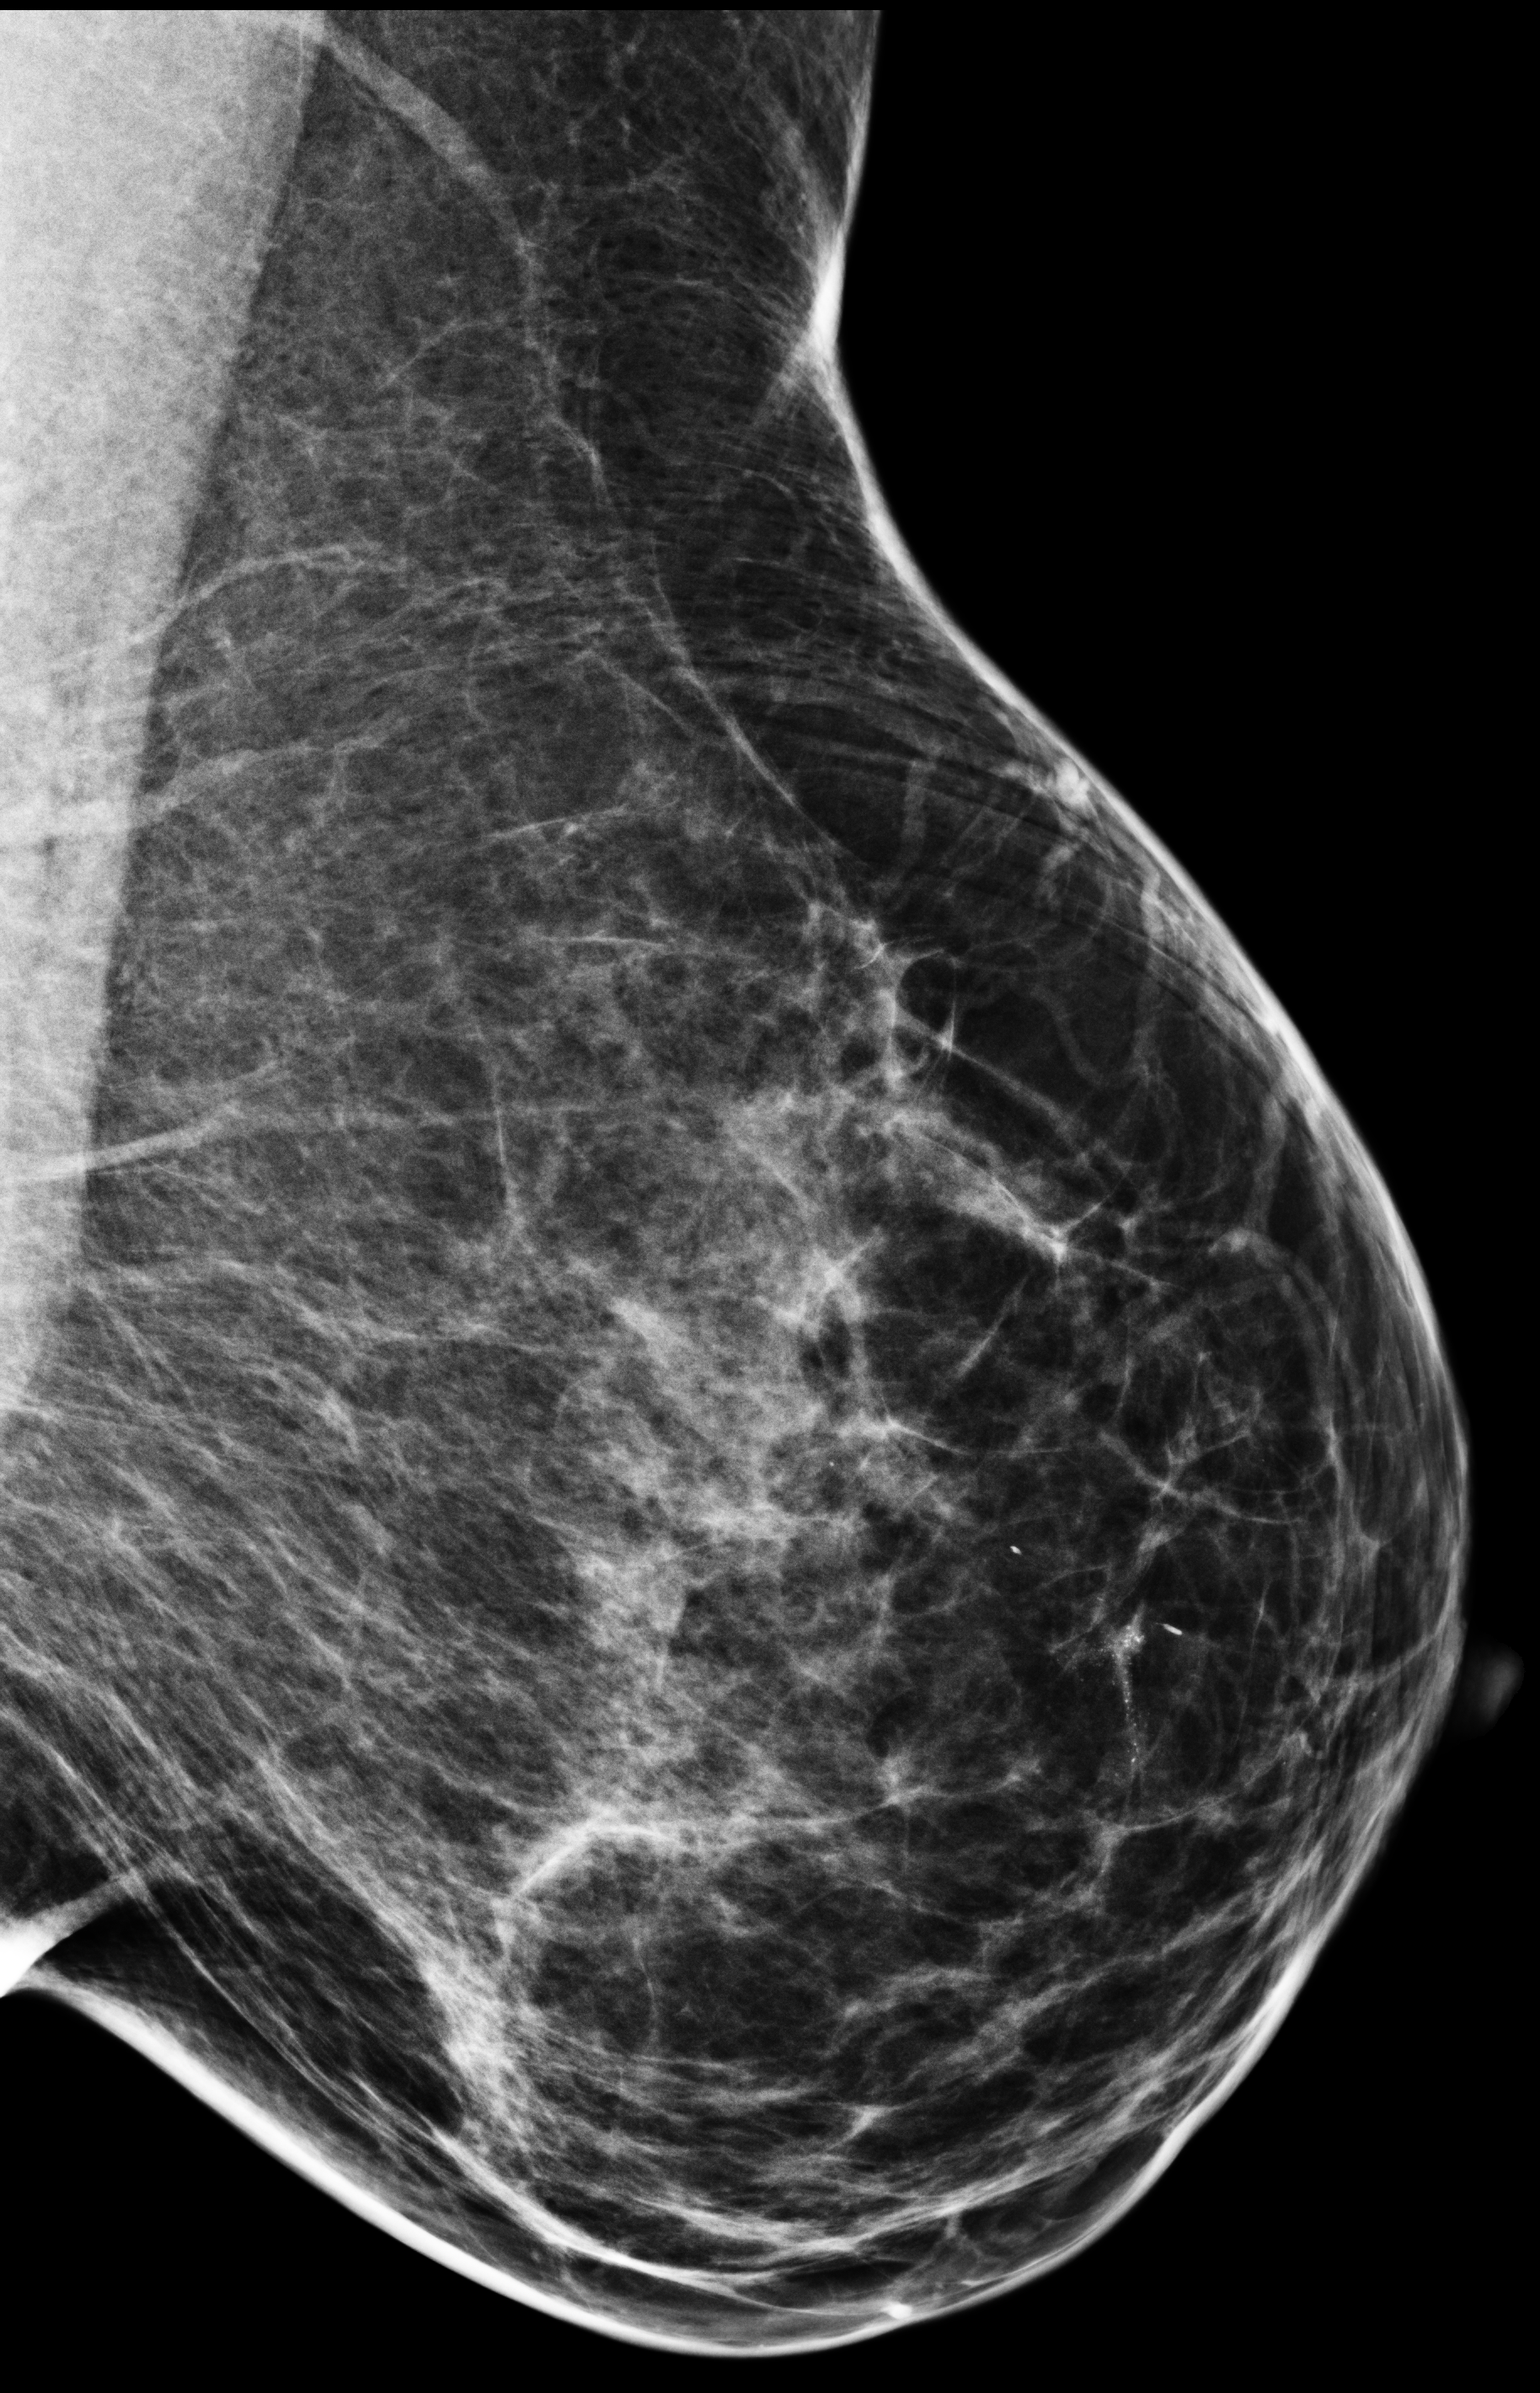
Mammogram of the left breast, mediolateral oblique view.
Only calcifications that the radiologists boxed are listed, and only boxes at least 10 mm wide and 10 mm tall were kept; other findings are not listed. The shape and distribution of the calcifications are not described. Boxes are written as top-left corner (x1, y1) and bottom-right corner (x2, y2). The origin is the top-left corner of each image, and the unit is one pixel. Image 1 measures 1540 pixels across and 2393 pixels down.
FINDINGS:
Calcifications are marked in image 1 (one box): (x1=1032, y1=1578, x2=1214, y2=1793).
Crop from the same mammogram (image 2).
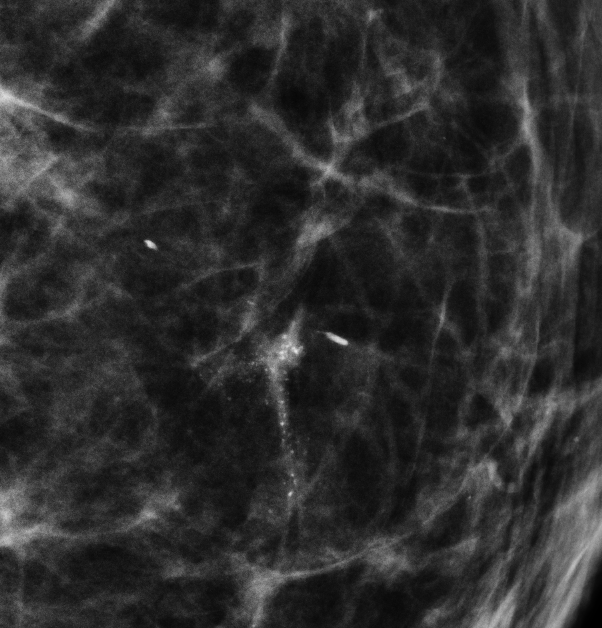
Within this crop (image 2) the box around the marked calcifications lies at (x1=170, y1=278, x2=386, y2=533).